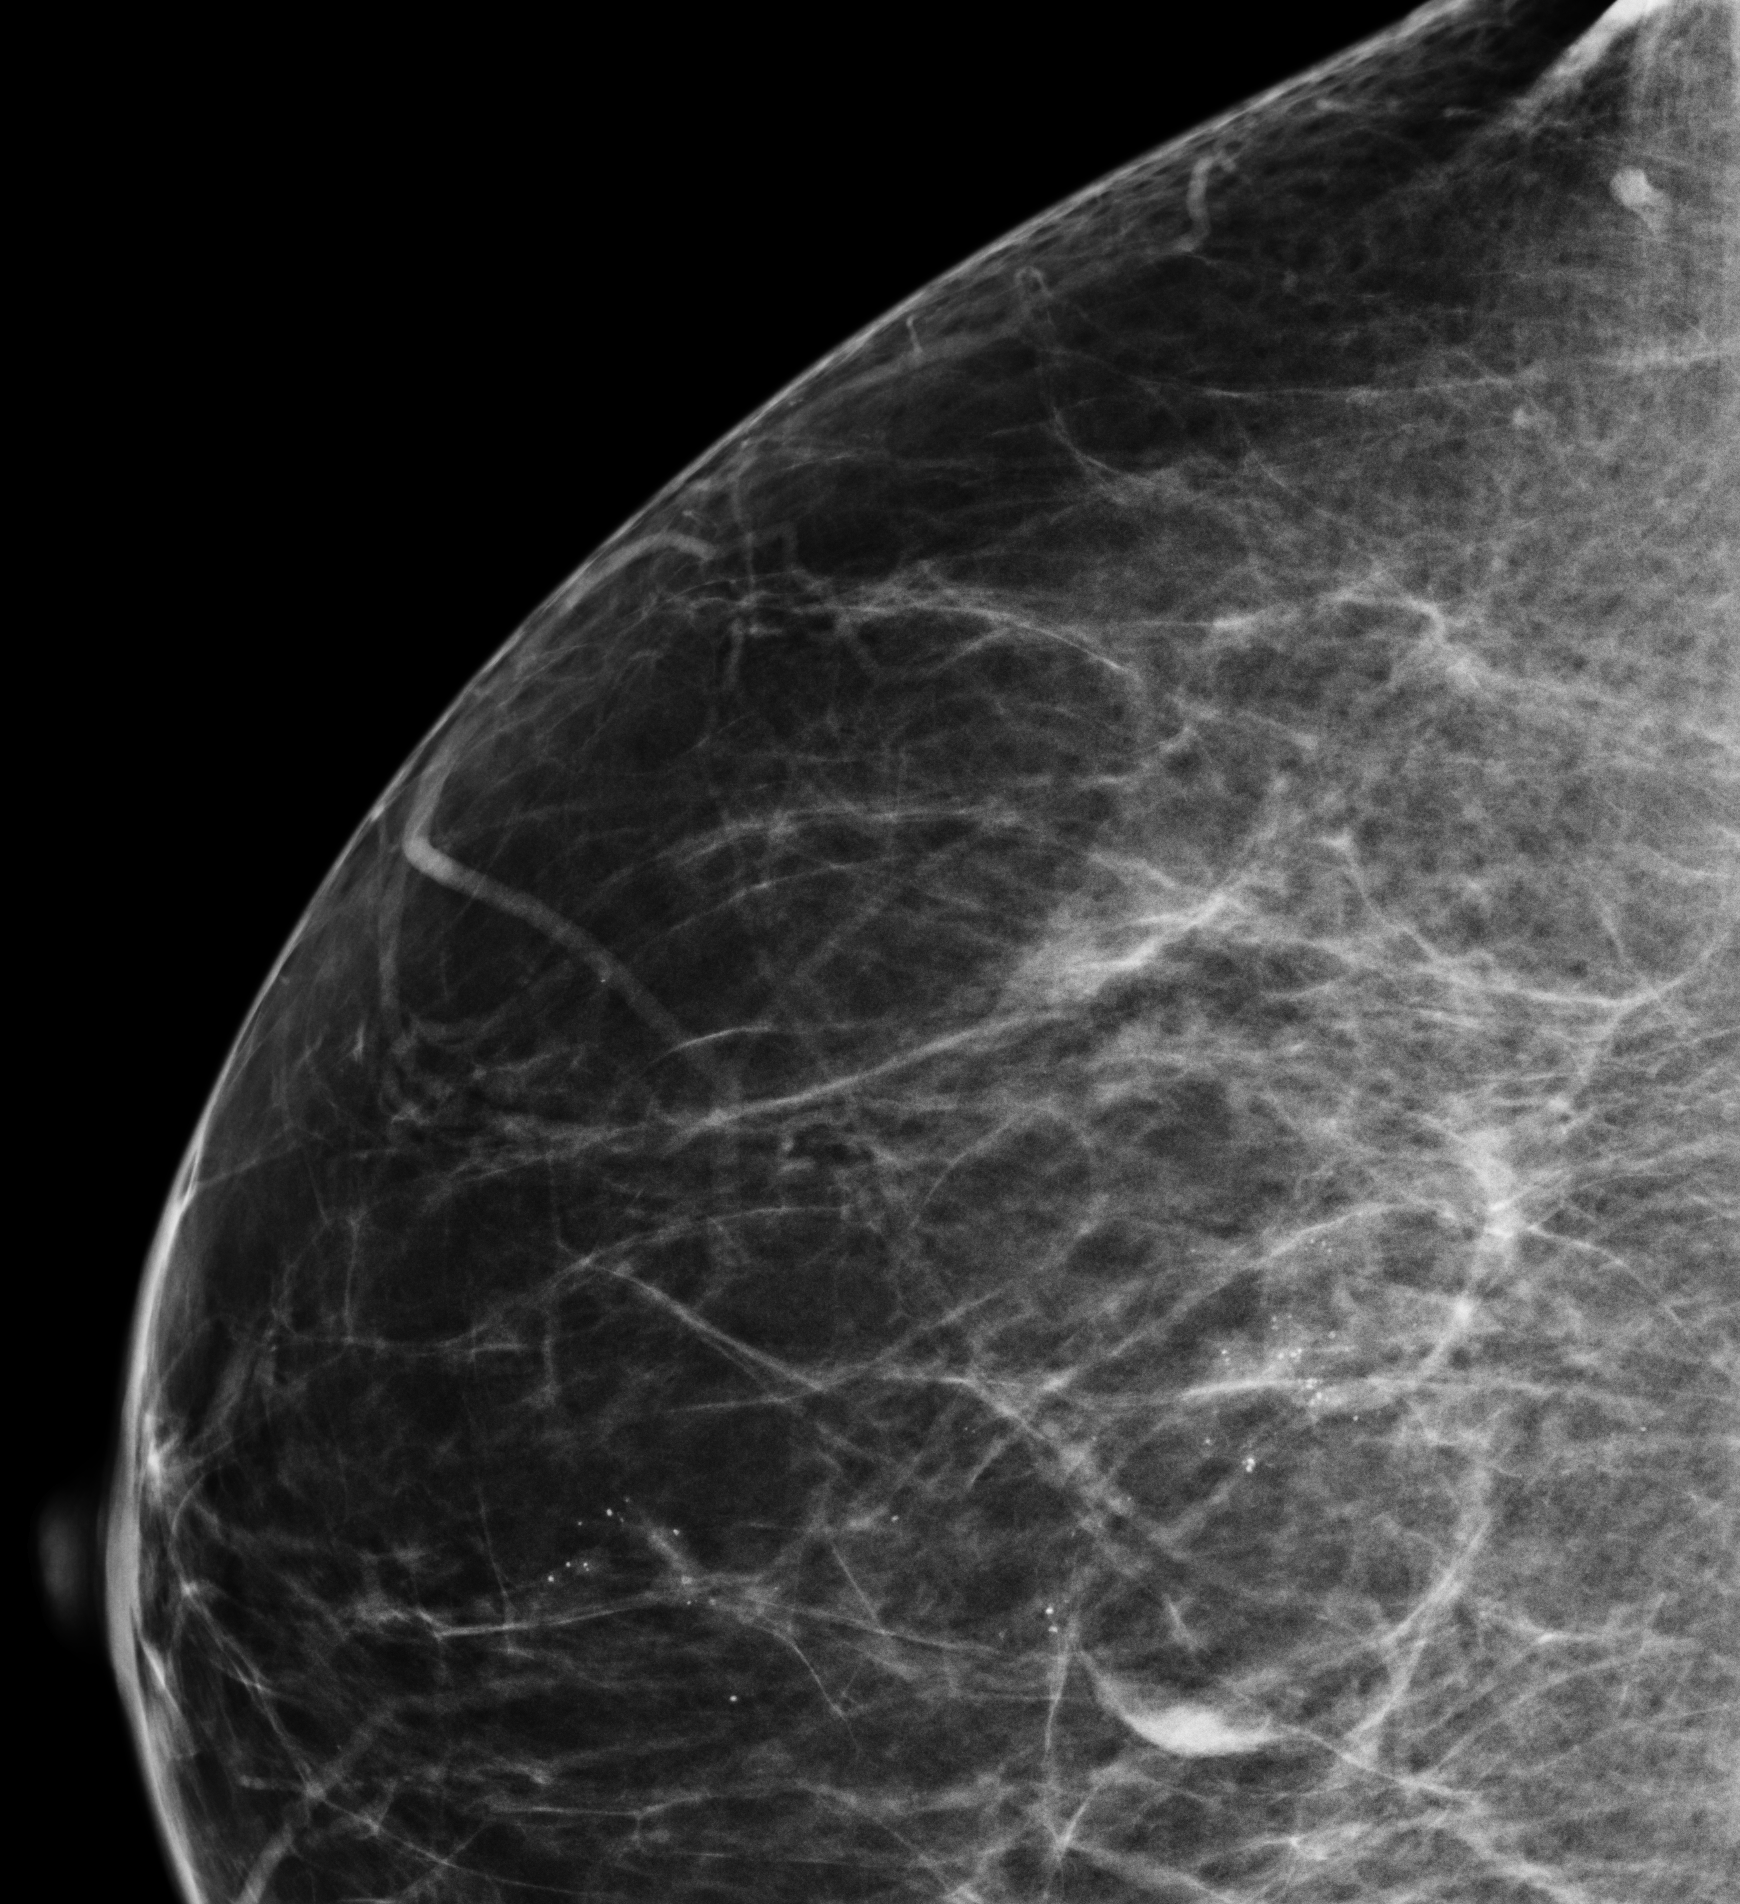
Part of a mammogram, cropped from the full view.
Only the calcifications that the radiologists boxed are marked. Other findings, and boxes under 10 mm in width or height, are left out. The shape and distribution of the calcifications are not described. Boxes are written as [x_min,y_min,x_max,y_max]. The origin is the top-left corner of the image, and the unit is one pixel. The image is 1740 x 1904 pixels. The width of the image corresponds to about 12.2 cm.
The radiologists marked calcifications: [464,1210,1668,1750].
Size of the box: about 84 x 38 mm (width x height).